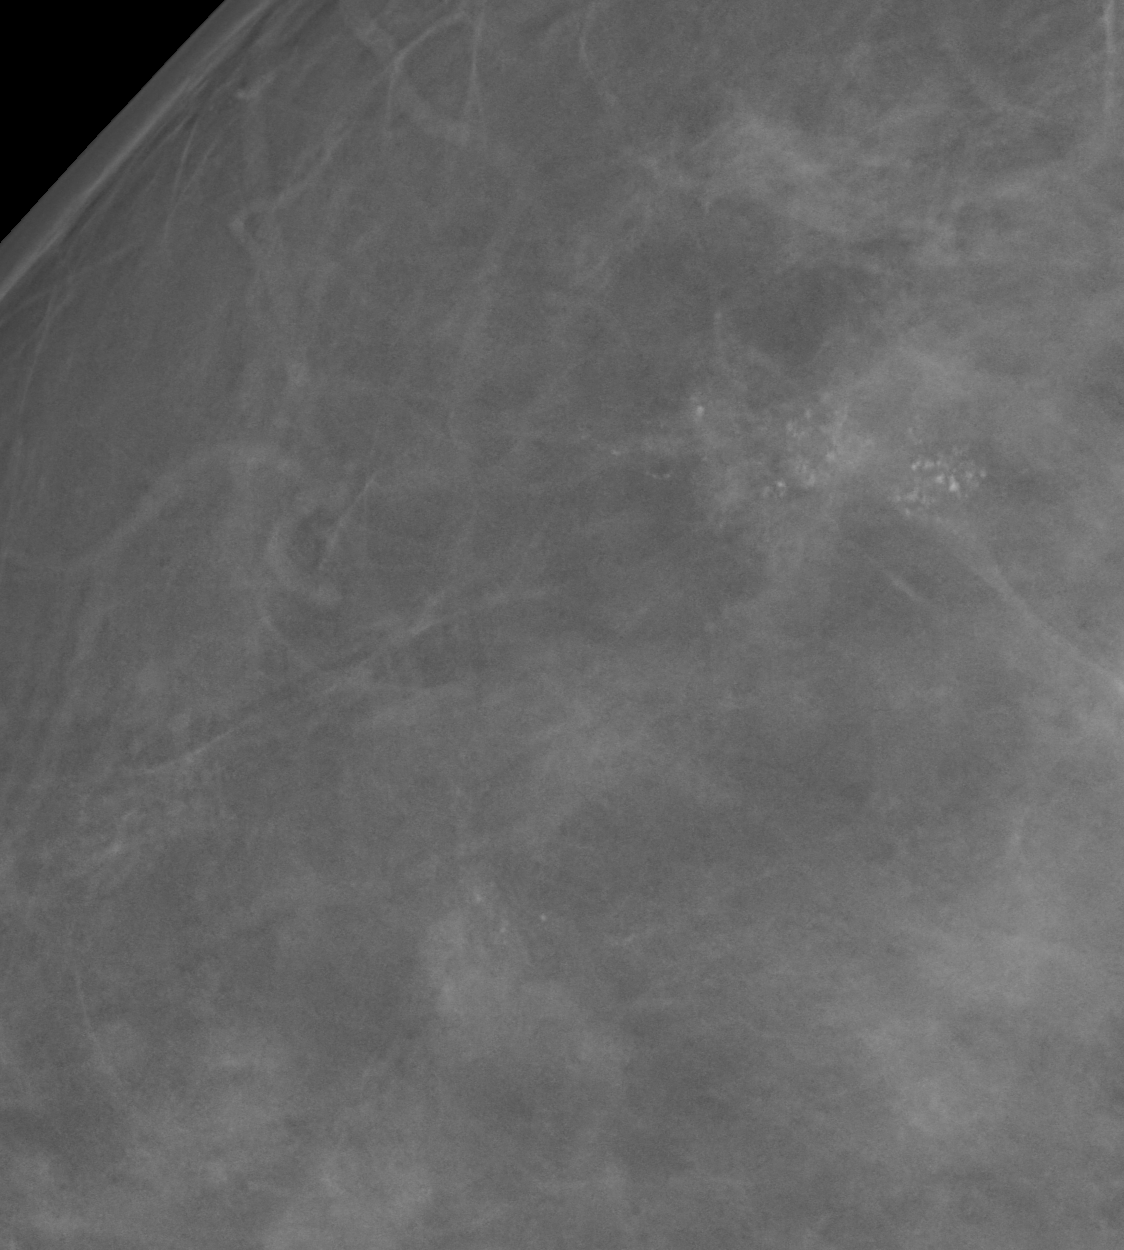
Close-up crop from a mammogram.
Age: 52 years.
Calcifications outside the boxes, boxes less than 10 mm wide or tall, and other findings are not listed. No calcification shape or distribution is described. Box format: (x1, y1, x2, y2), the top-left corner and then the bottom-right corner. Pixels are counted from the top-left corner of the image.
In the image, one box marks calcifications, at (623, 379, 998, 588).